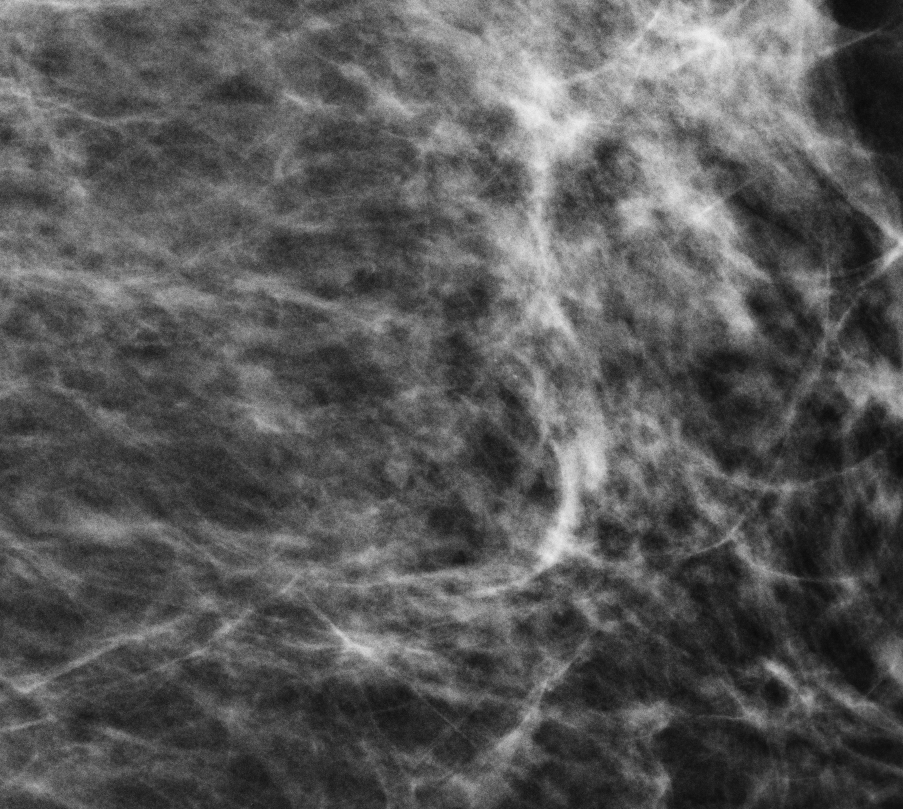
Close-up crop from a mammogram.
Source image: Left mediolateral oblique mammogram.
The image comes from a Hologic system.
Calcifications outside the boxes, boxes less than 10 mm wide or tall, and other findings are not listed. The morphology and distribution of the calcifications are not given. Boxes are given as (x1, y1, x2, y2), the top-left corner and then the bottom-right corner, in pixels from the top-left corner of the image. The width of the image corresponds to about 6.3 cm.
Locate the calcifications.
The radiologists marked calcifications: (477, 222, 621, 455).
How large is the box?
The box measures about 10 x 16 mm (width x height).